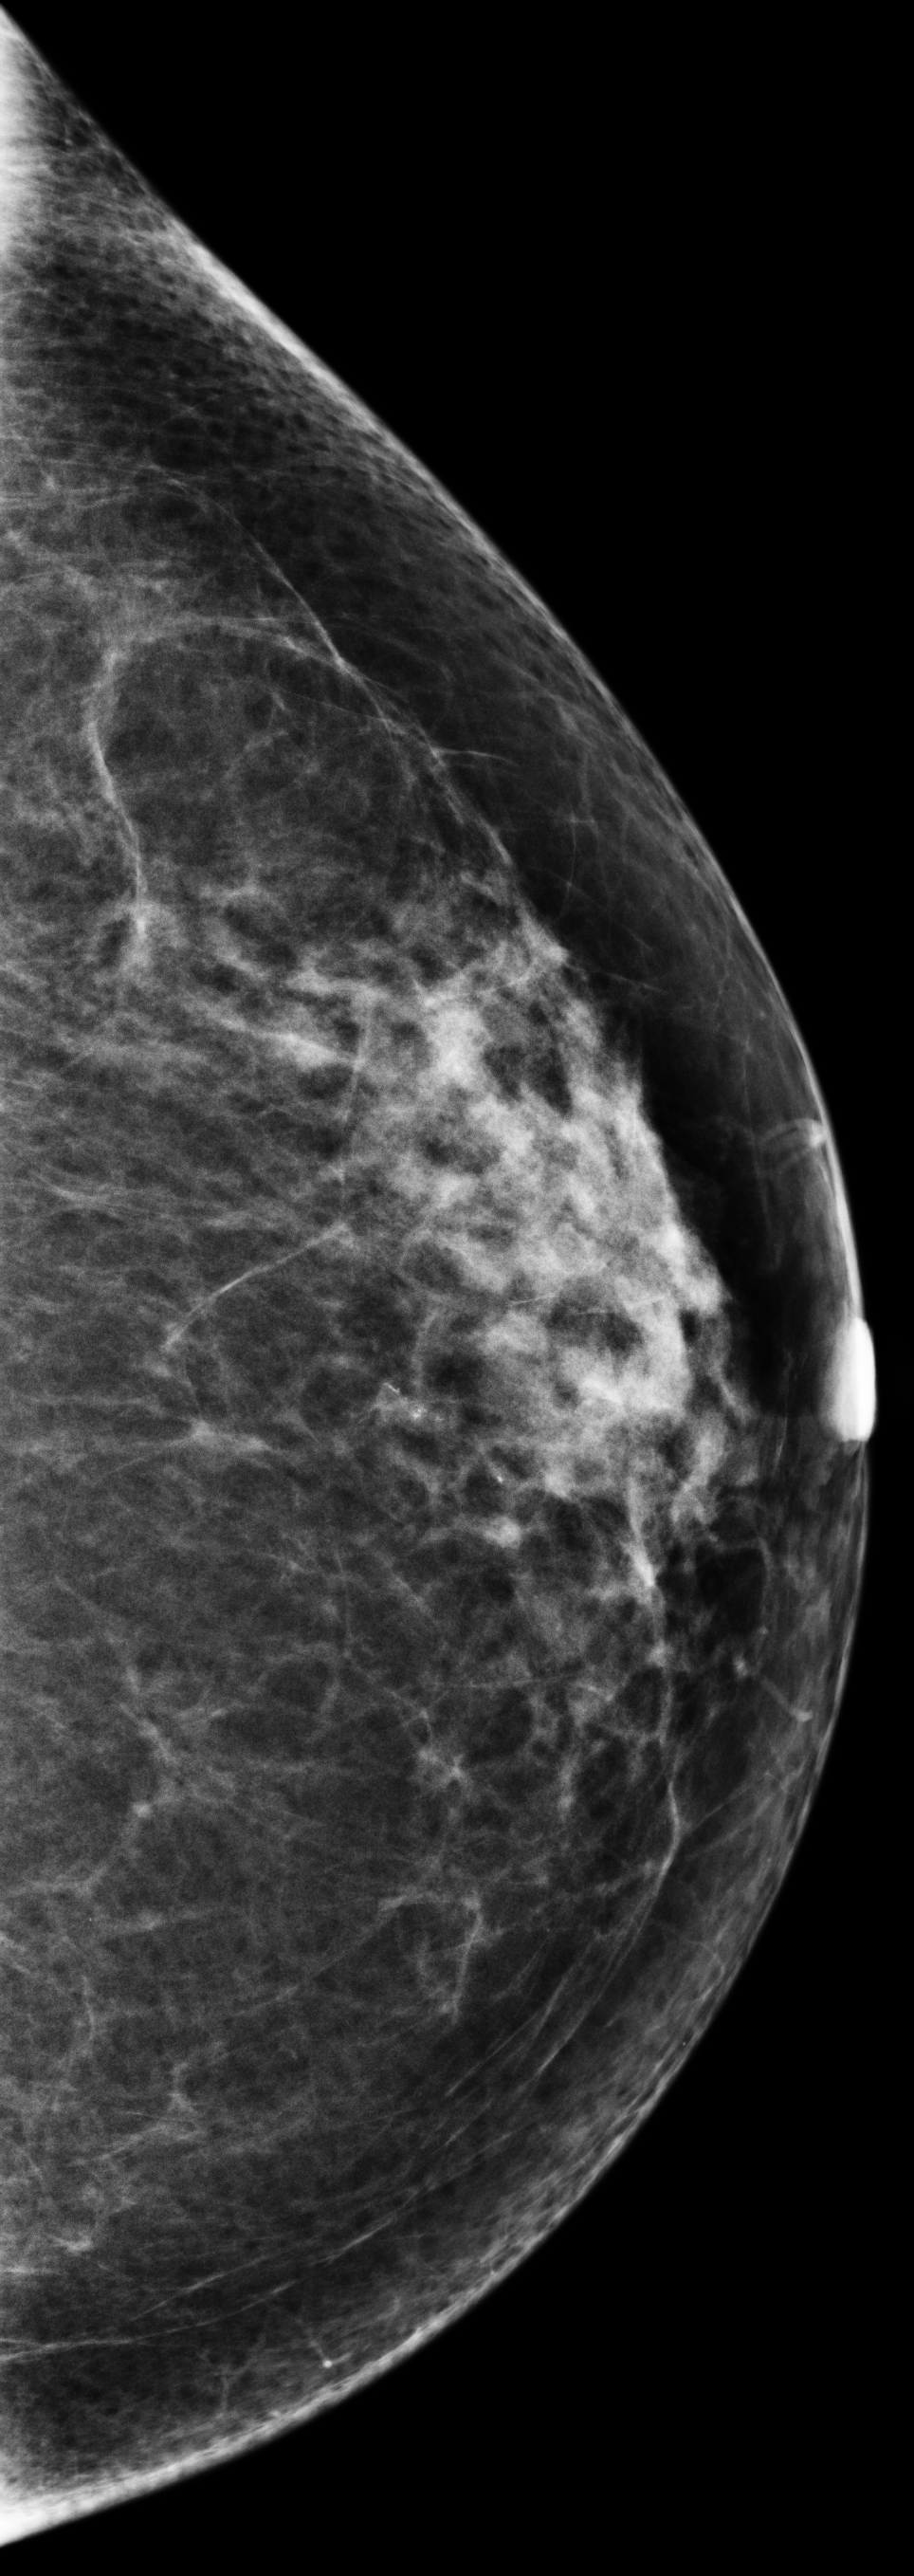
Digital mammography, left breast, craniocaudal (CC) projection.
Acquired on a Hologic unit.
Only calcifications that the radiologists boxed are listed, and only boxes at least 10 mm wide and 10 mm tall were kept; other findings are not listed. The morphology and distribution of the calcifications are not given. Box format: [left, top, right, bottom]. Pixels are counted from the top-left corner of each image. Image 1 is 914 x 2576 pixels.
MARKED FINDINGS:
Marked in image 1: microcalcifications, at [352, 1345, 531, 1507].
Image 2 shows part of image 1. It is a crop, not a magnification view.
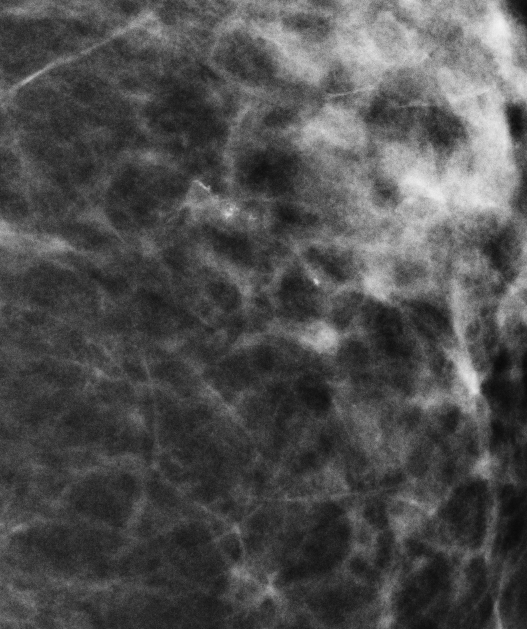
The radiologists marked microcalcifications in image 2: [160, 140, 349, 311].